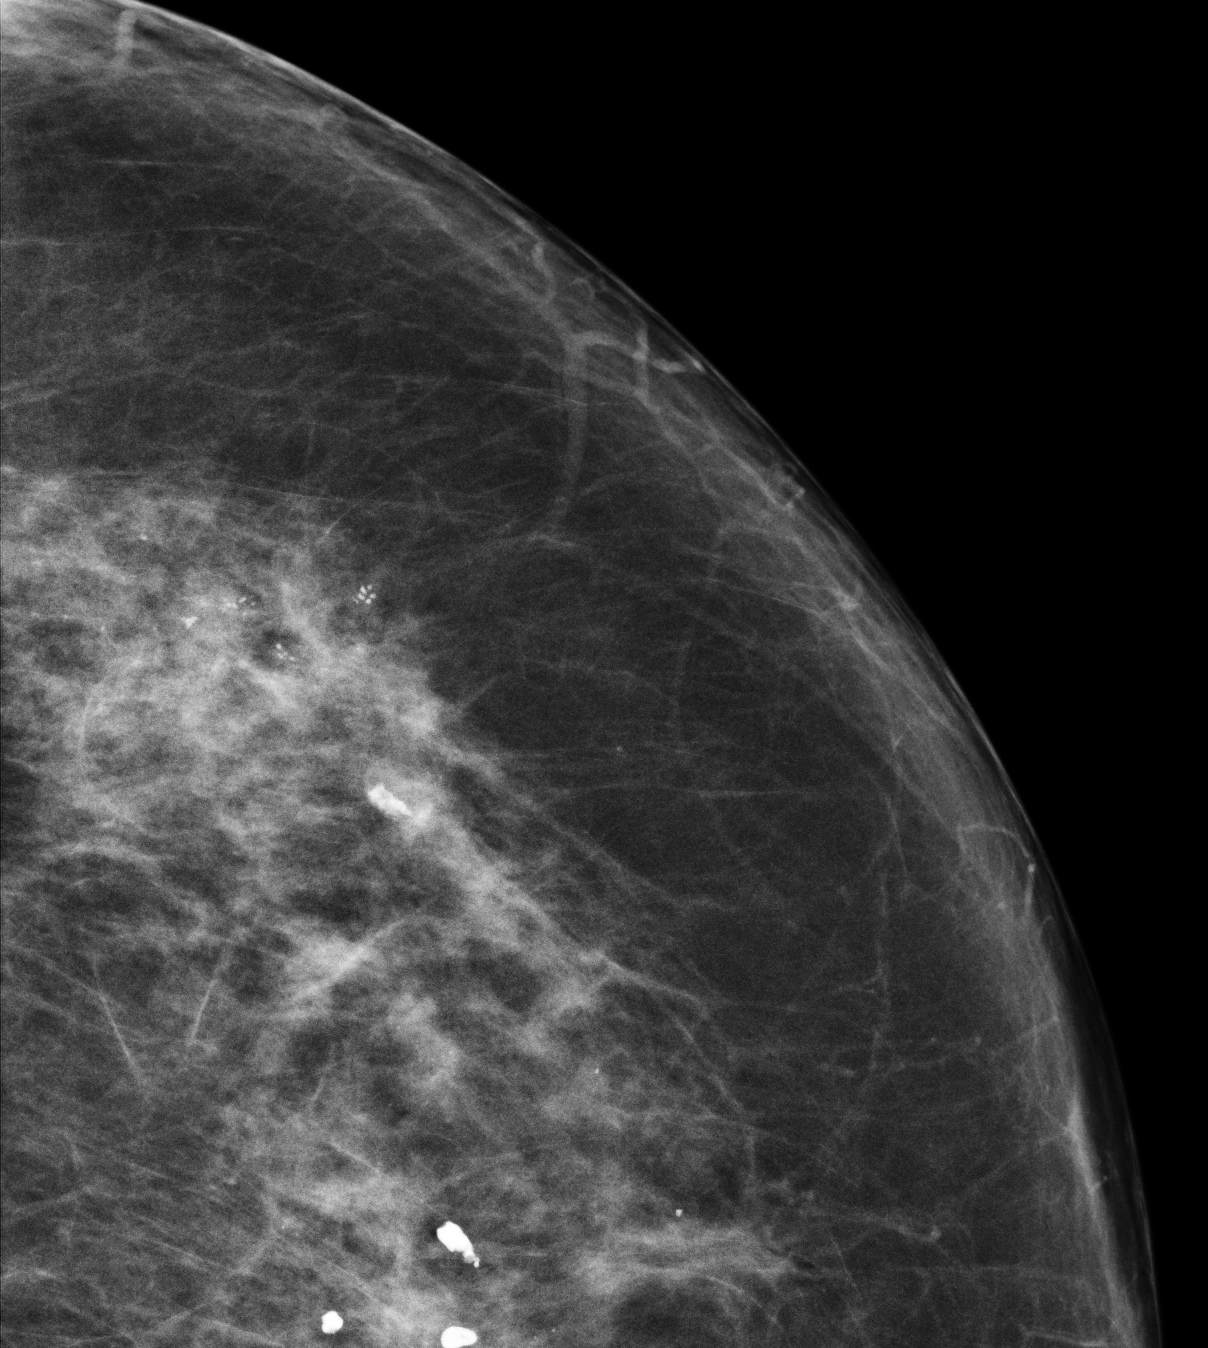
Cropped detail of a digital mammogram.
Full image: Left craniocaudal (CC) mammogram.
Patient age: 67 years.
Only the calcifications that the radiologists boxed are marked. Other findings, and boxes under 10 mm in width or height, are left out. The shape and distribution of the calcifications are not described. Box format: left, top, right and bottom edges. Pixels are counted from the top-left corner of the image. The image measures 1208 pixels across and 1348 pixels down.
{"finding": "microcalcifications", "boxes": [{"left": 49, "top": 422, "right": 399, "bottom": 772}]}